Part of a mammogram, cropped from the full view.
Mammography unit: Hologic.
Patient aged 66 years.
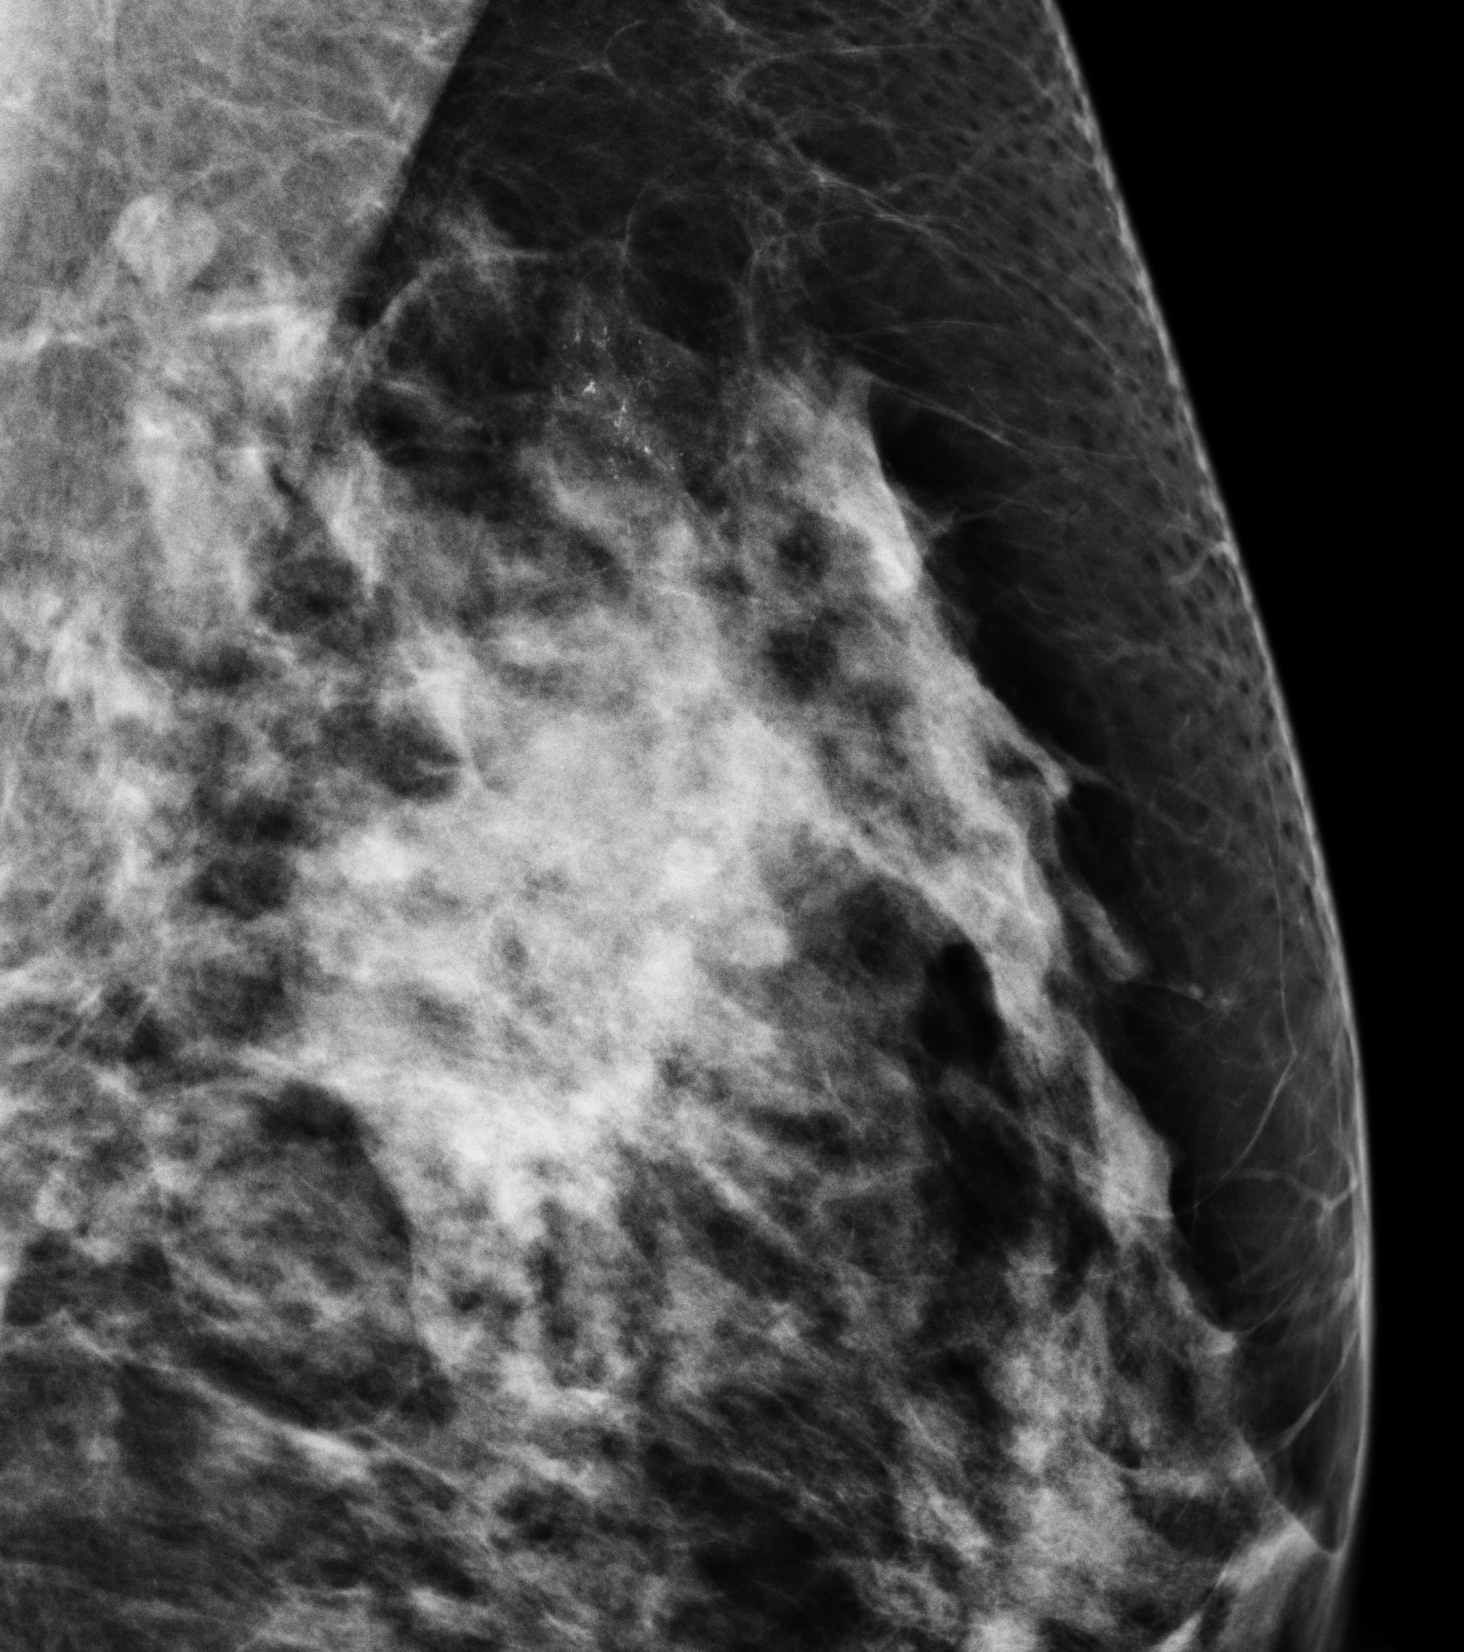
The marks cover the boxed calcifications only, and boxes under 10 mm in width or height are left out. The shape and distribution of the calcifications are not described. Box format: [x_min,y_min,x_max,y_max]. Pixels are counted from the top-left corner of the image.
{"finding": "microcalcifications", "boxes": [[403,187,845,629]]}